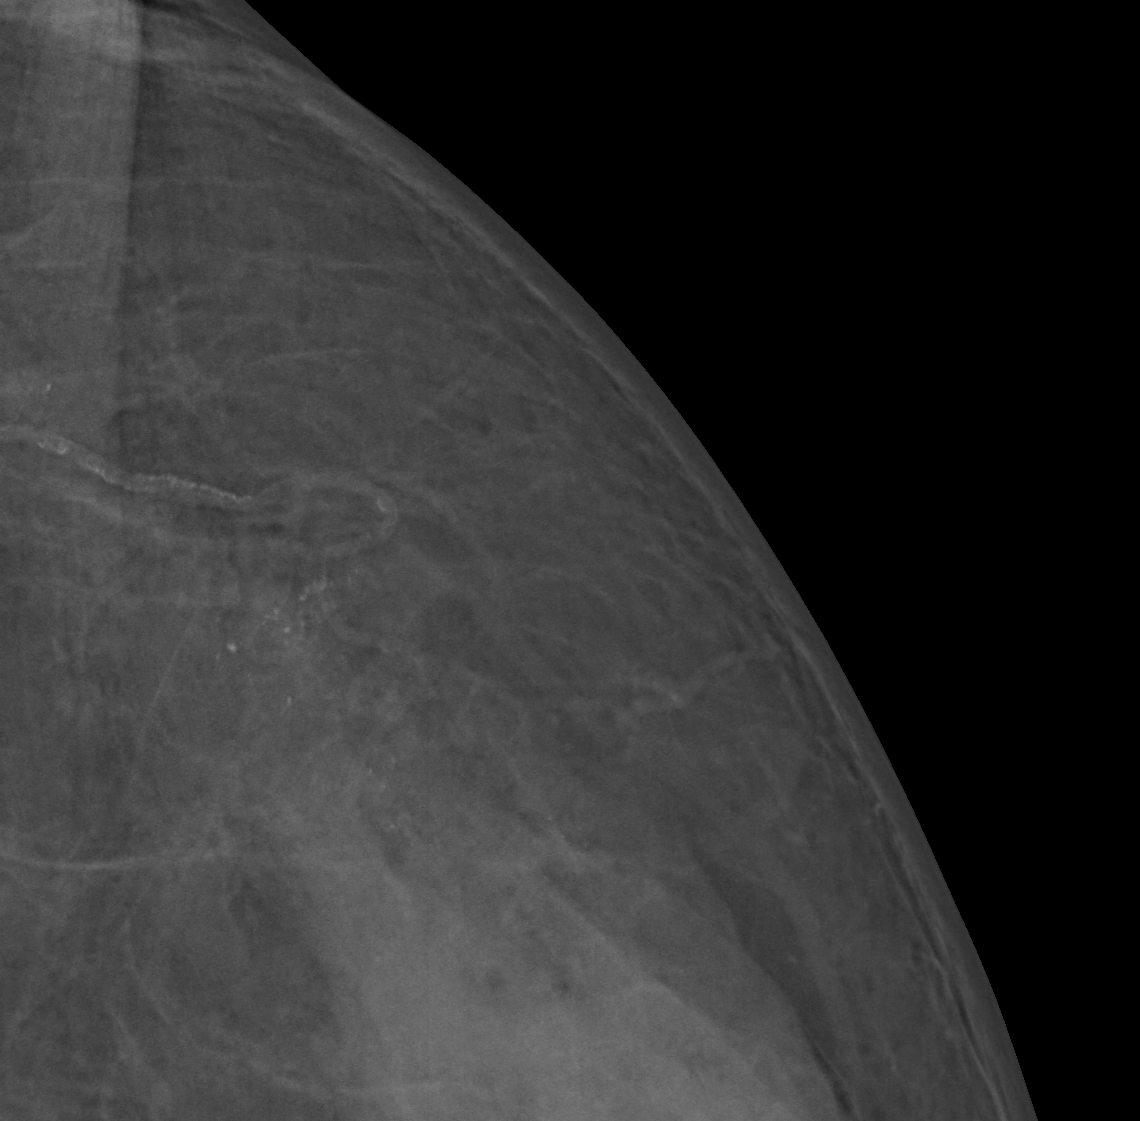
Cropped detail of a digital mammogram.
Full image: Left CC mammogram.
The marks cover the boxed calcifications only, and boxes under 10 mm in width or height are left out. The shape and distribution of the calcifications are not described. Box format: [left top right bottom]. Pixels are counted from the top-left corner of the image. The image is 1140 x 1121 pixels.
Marked calcifications: [192 557 454 850]